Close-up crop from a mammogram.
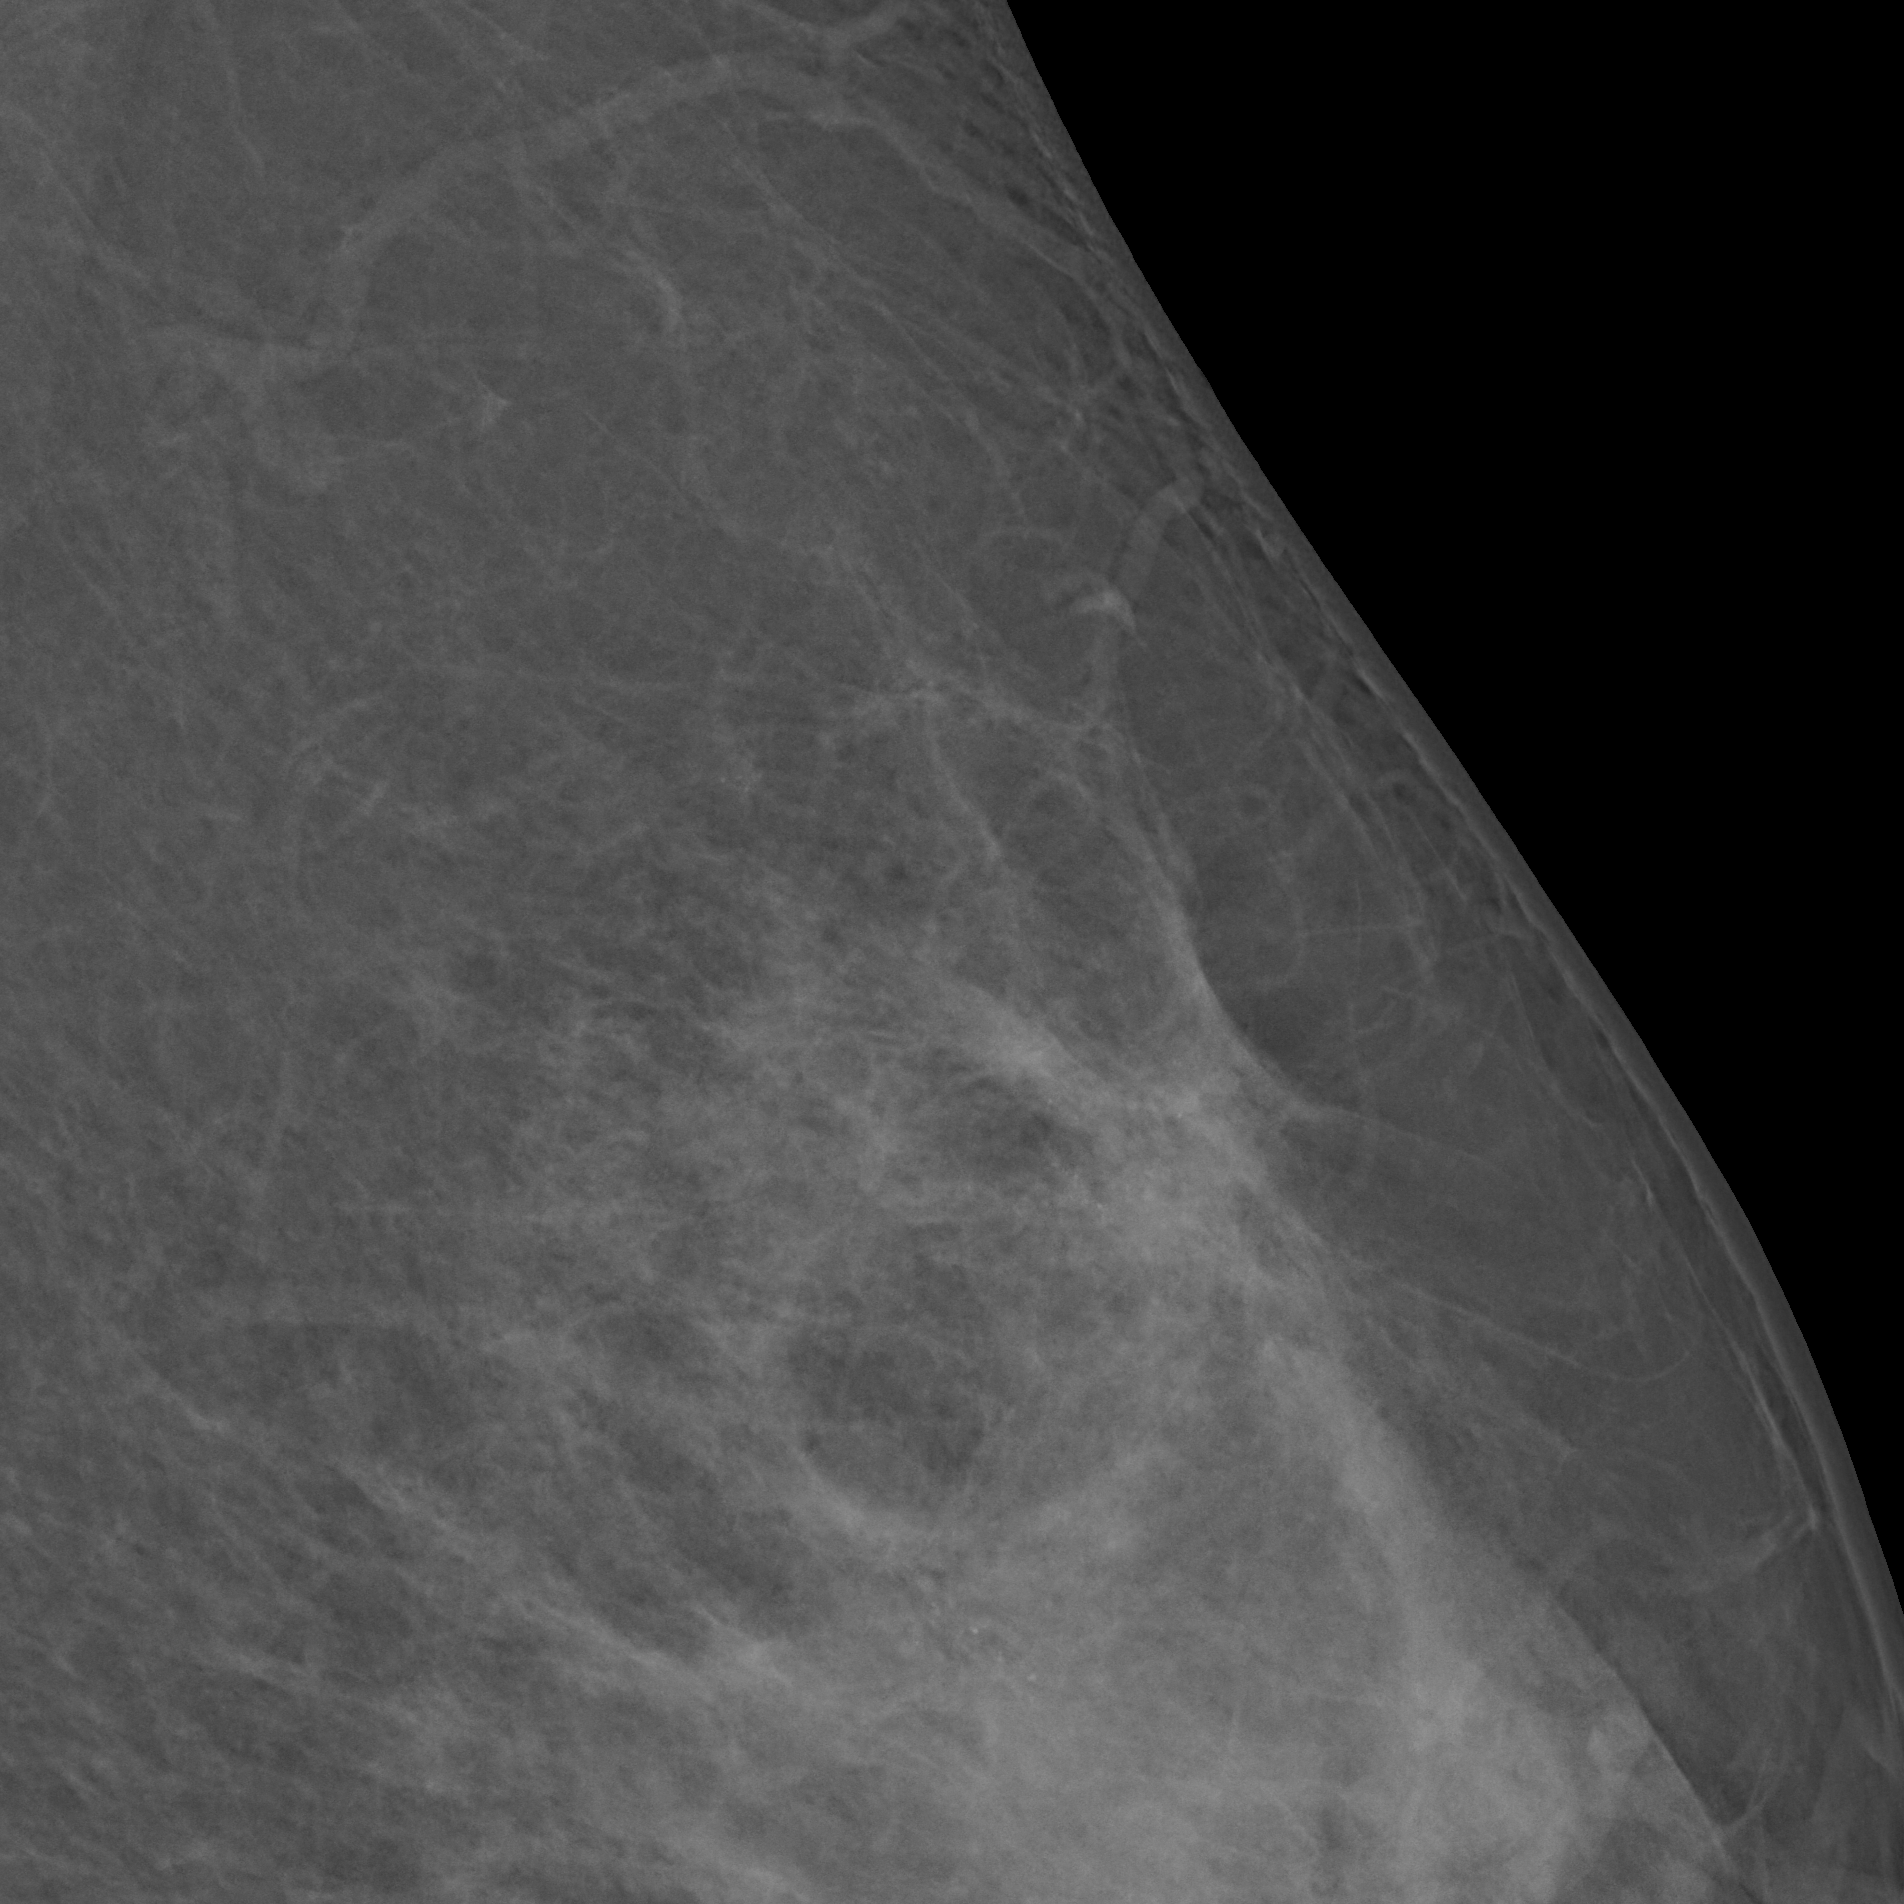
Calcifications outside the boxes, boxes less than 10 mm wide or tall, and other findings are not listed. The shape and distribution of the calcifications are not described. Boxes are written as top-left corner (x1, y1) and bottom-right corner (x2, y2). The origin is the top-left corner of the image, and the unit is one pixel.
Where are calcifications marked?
Calcifications are marked (one box): {"x1": 926, "y1": 996, "x2": 1257, "y2": 1736}.